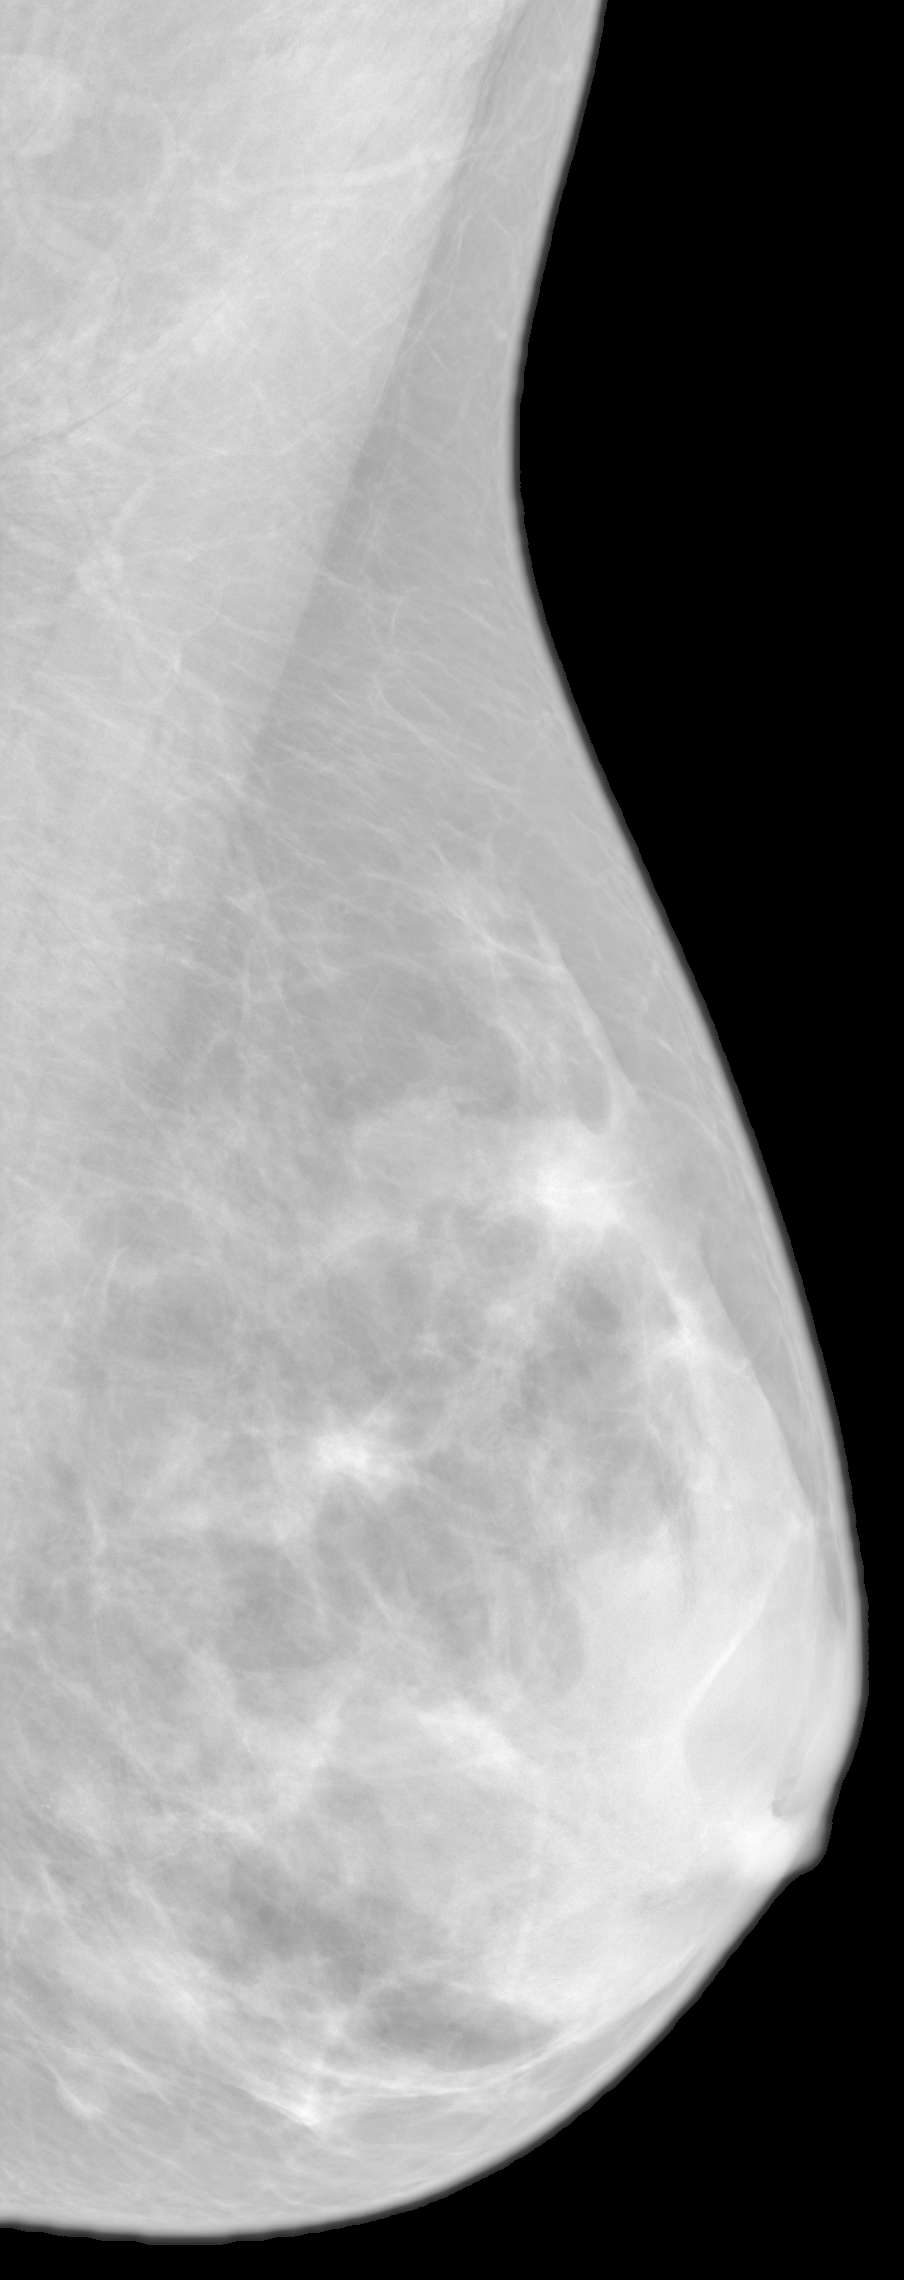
Left MLO mammogram.
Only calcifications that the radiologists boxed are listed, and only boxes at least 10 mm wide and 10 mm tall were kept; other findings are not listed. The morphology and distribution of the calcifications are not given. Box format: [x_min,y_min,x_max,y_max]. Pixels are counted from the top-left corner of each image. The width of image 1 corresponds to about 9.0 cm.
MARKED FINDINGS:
The radiologists marked calcifications in image 1: [37,1755,148,1866].
Size of the box: about 11 x 11 mm (width x height).
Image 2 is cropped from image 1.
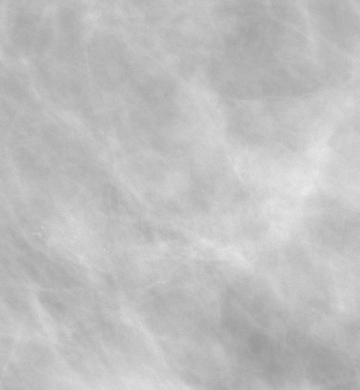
The marked calcifications lie within [28,183,139,294] in image 2.